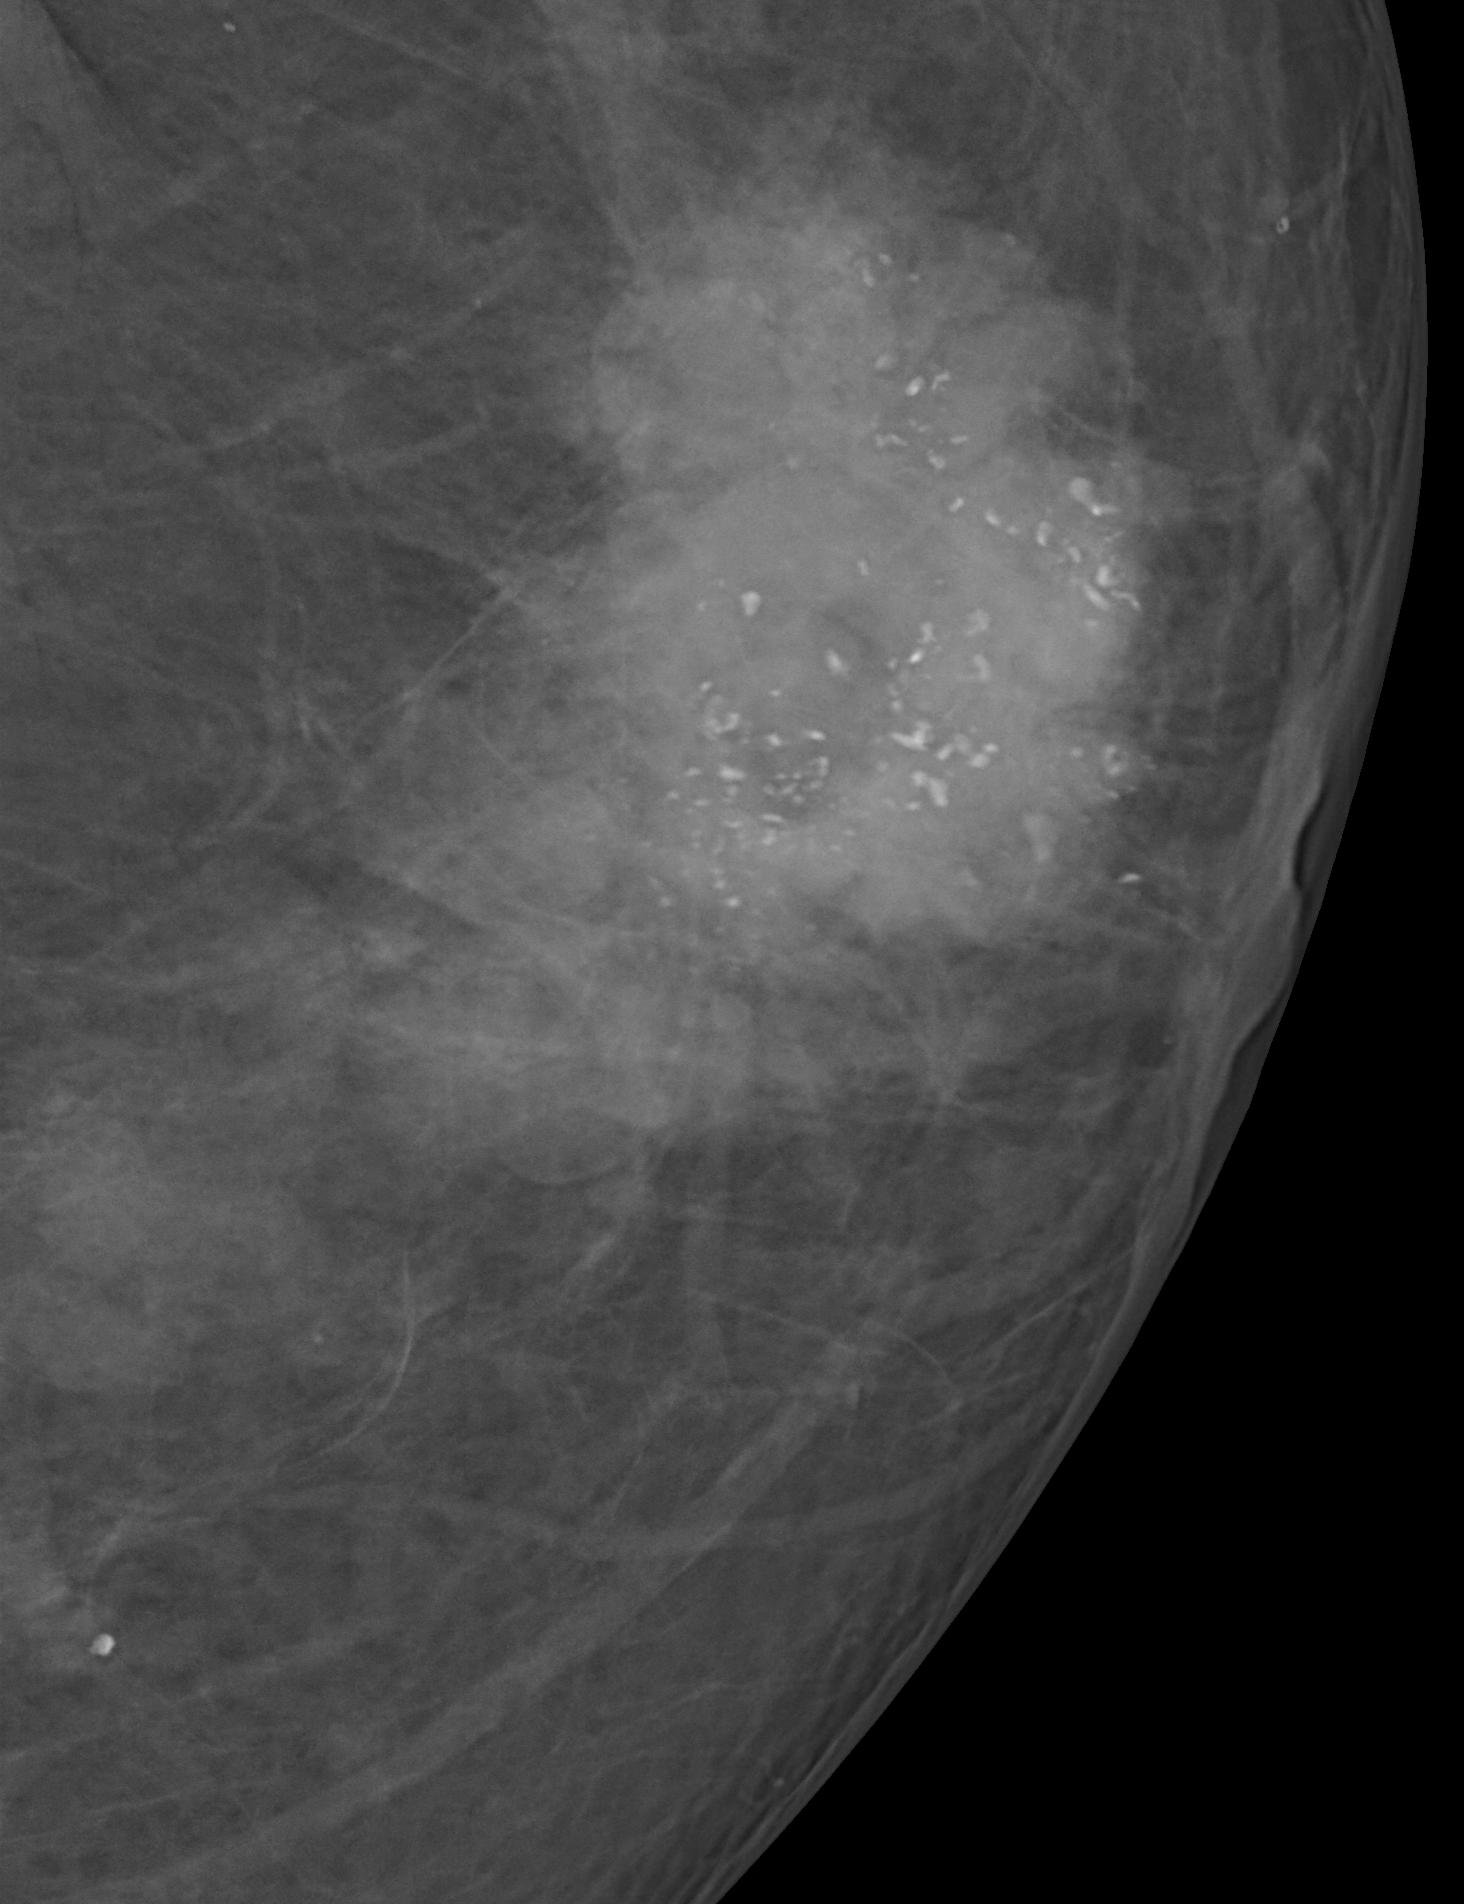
Part of a mammogram, cropped from the full view.
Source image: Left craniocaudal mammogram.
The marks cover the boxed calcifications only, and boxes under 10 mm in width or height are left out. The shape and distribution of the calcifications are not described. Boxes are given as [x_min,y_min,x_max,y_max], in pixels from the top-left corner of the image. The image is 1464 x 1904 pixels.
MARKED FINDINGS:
Marked: microcalcifications, at [619,204,1186,924].